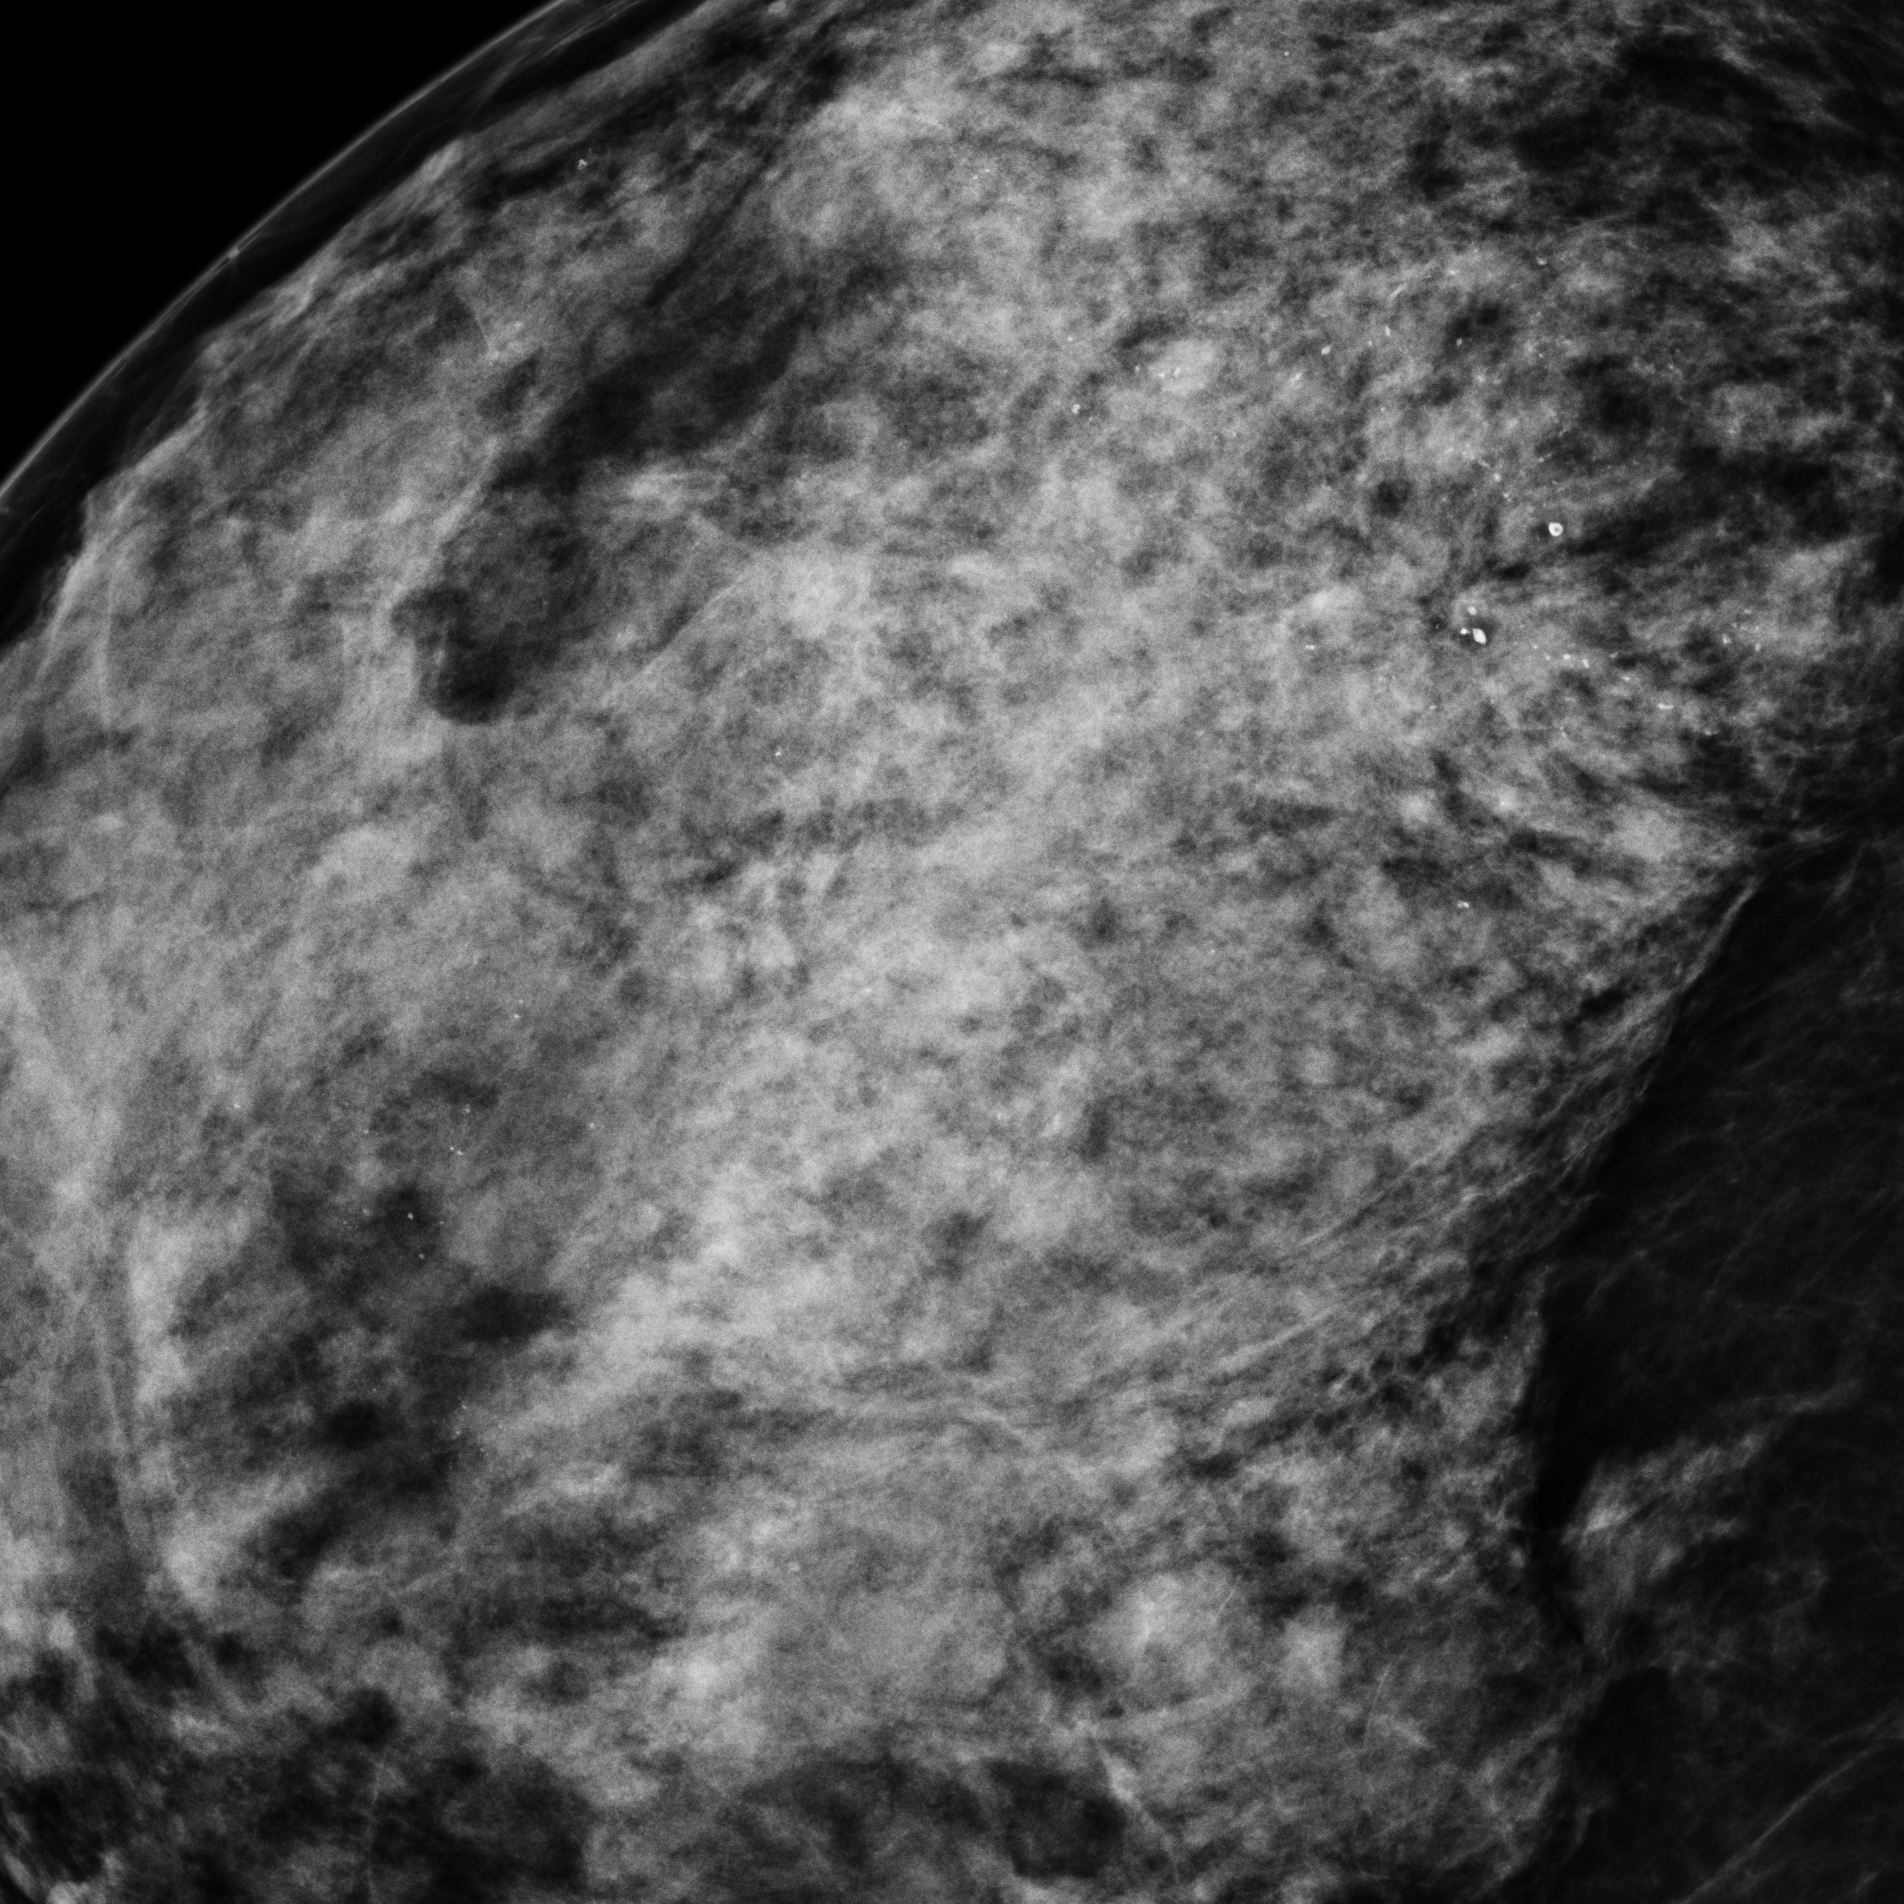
Part of a mammogram, cropped from the full view.
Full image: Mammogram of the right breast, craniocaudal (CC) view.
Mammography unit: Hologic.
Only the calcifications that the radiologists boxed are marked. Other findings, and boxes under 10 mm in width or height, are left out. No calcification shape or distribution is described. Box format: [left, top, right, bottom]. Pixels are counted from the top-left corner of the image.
{"finding": "microcalcifications", "boxes": [[308, 993, 565, 1305], [1048, 253, 1836, 835]]}